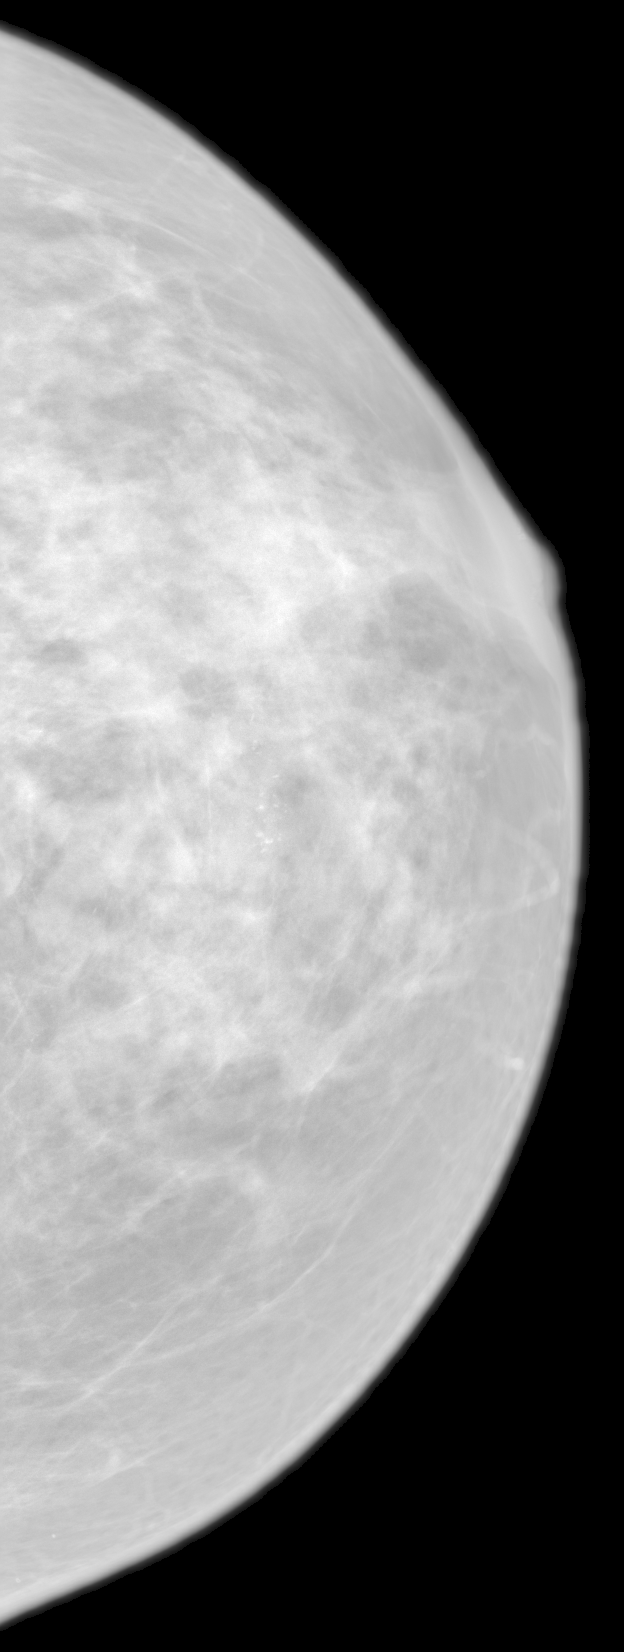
Digital mammography, left breast, CC projection.
Acquired on a GE unit.
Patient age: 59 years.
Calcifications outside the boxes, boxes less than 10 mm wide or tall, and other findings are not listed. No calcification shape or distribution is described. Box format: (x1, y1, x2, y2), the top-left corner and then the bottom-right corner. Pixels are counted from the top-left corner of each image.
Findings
Microcalcifications are marked in image 1 (one box): (202, 766, 311, 888).
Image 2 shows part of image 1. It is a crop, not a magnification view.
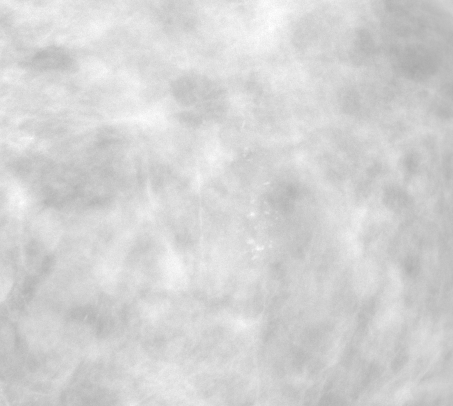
In image 2, the box around the marked calcifications lies at (193, 173, 302, 295).